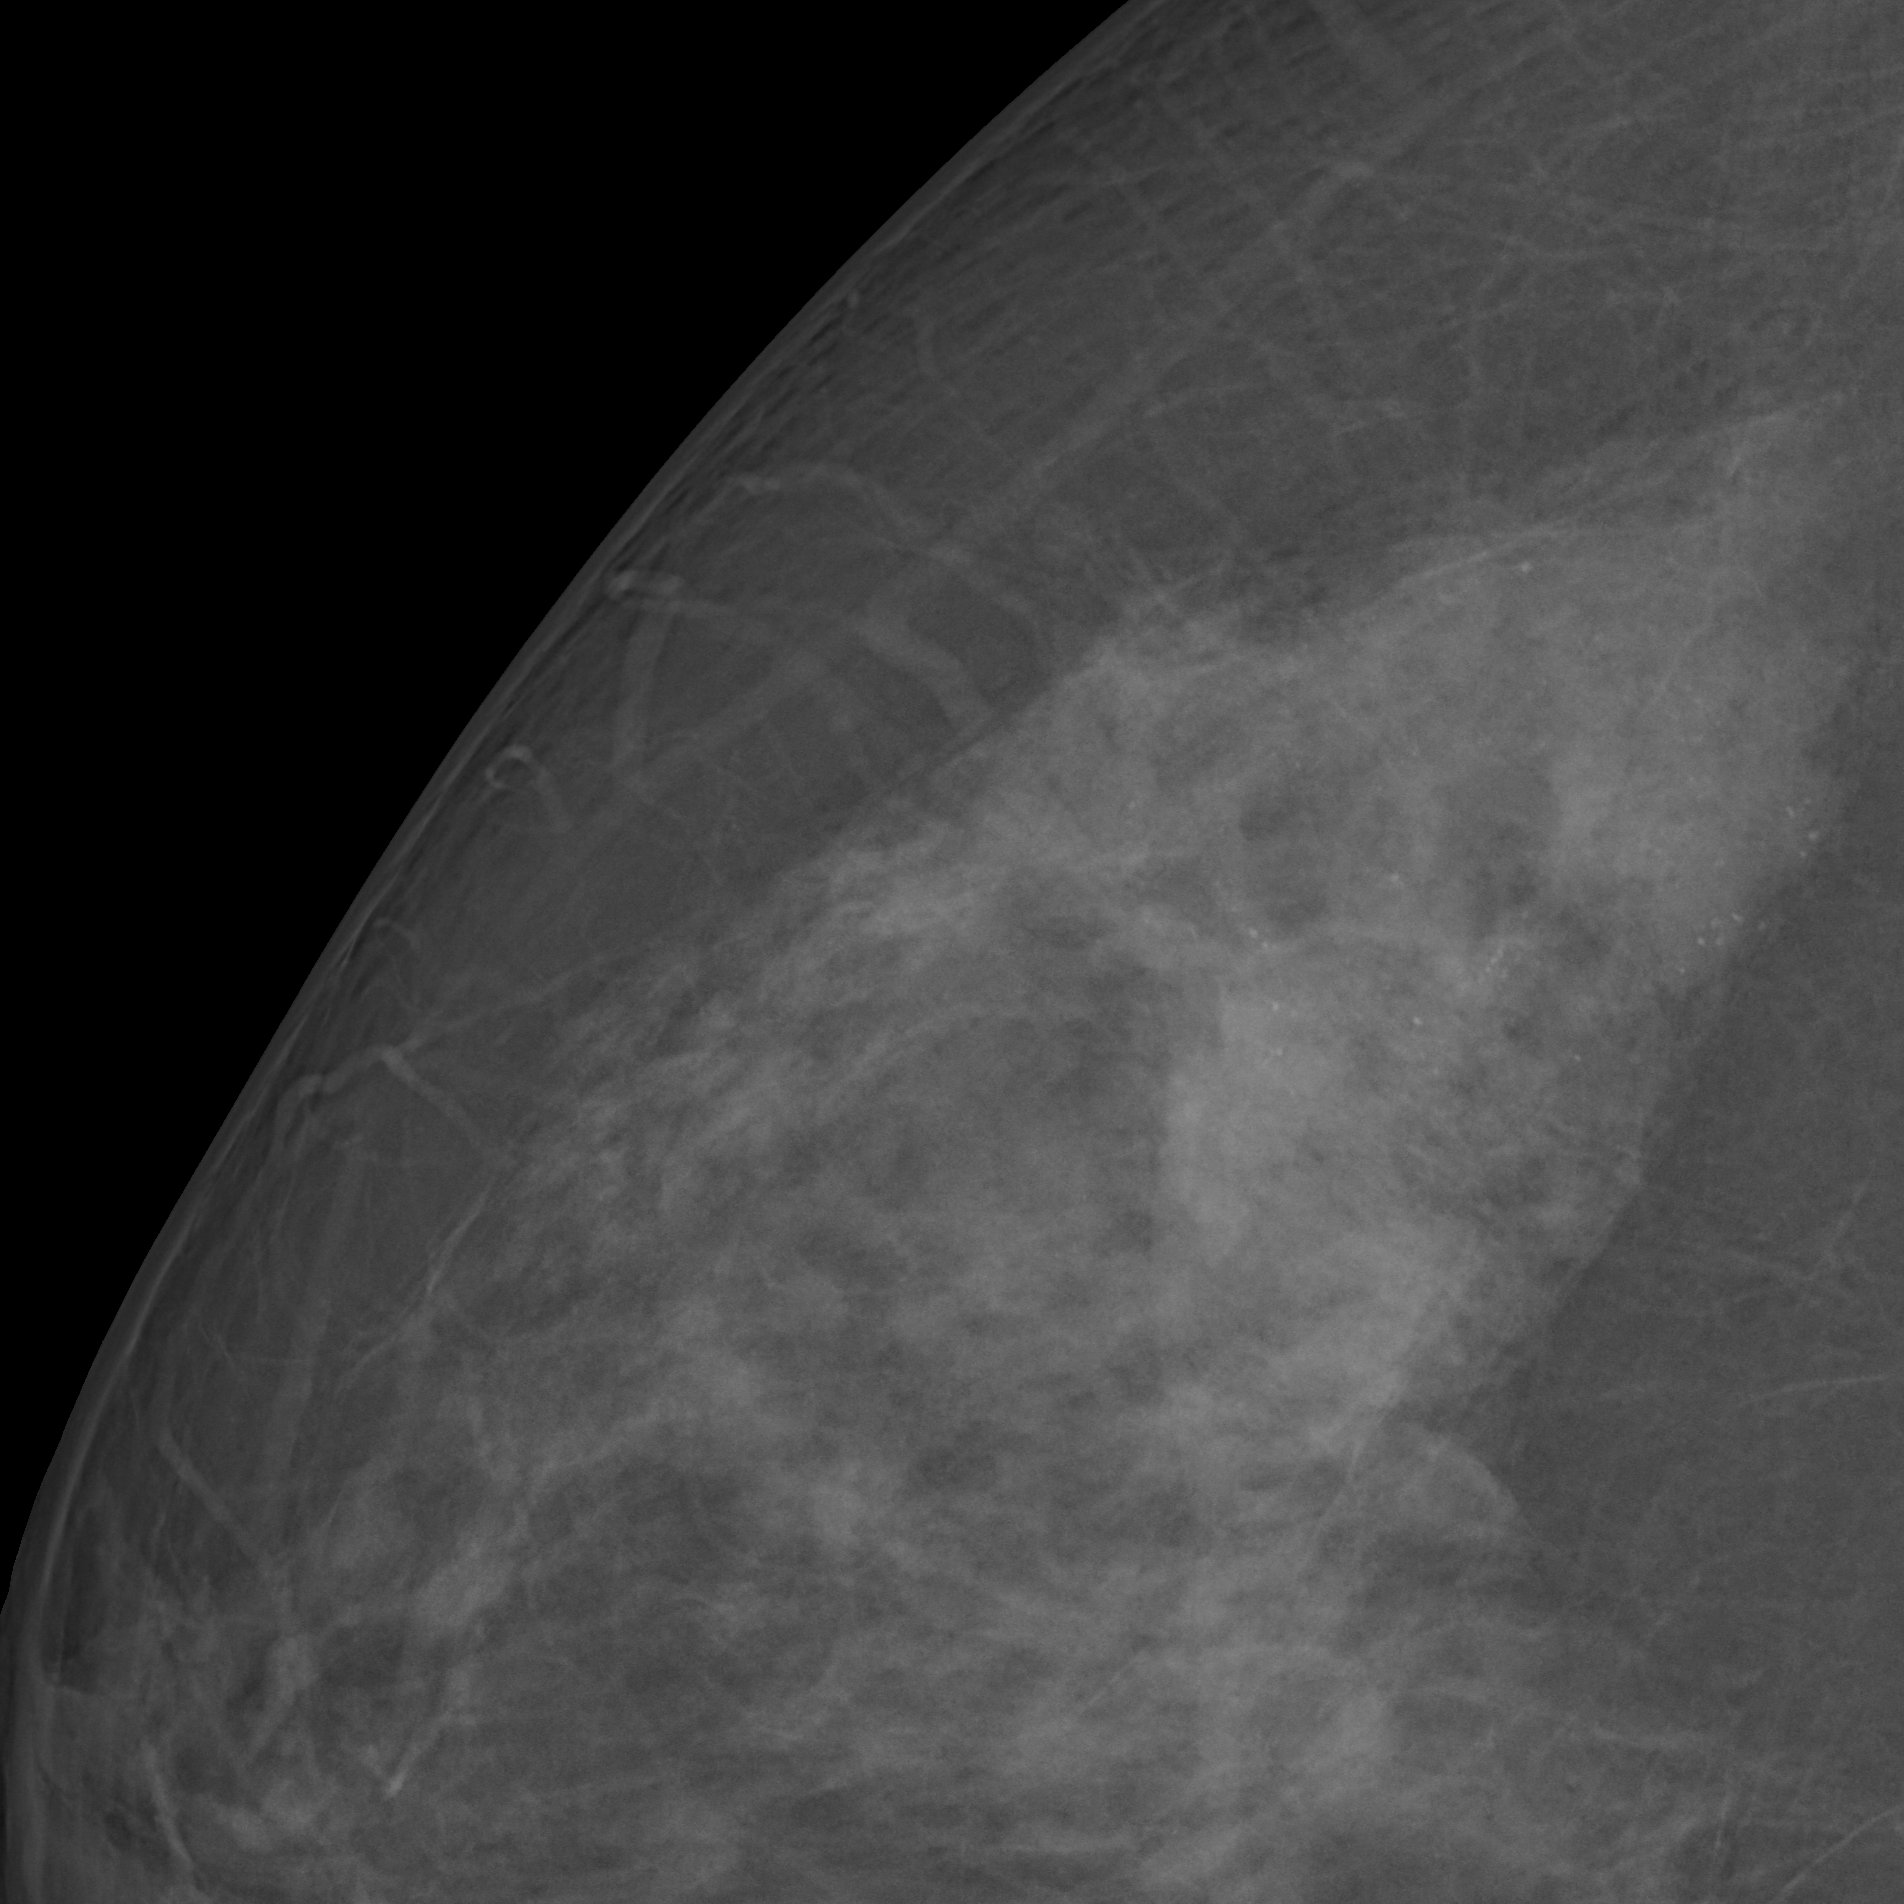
Cropped detail of a digital mammogram.
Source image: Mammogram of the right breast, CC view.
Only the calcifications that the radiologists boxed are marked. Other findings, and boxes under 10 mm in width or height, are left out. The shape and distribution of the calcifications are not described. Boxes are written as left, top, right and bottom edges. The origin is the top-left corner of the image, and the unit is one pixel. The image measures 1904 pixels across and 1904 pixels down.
In the image, one box marks calcifications, at {"left": 1101, "top": 531, "right": 1861, "bottom": 1213}.